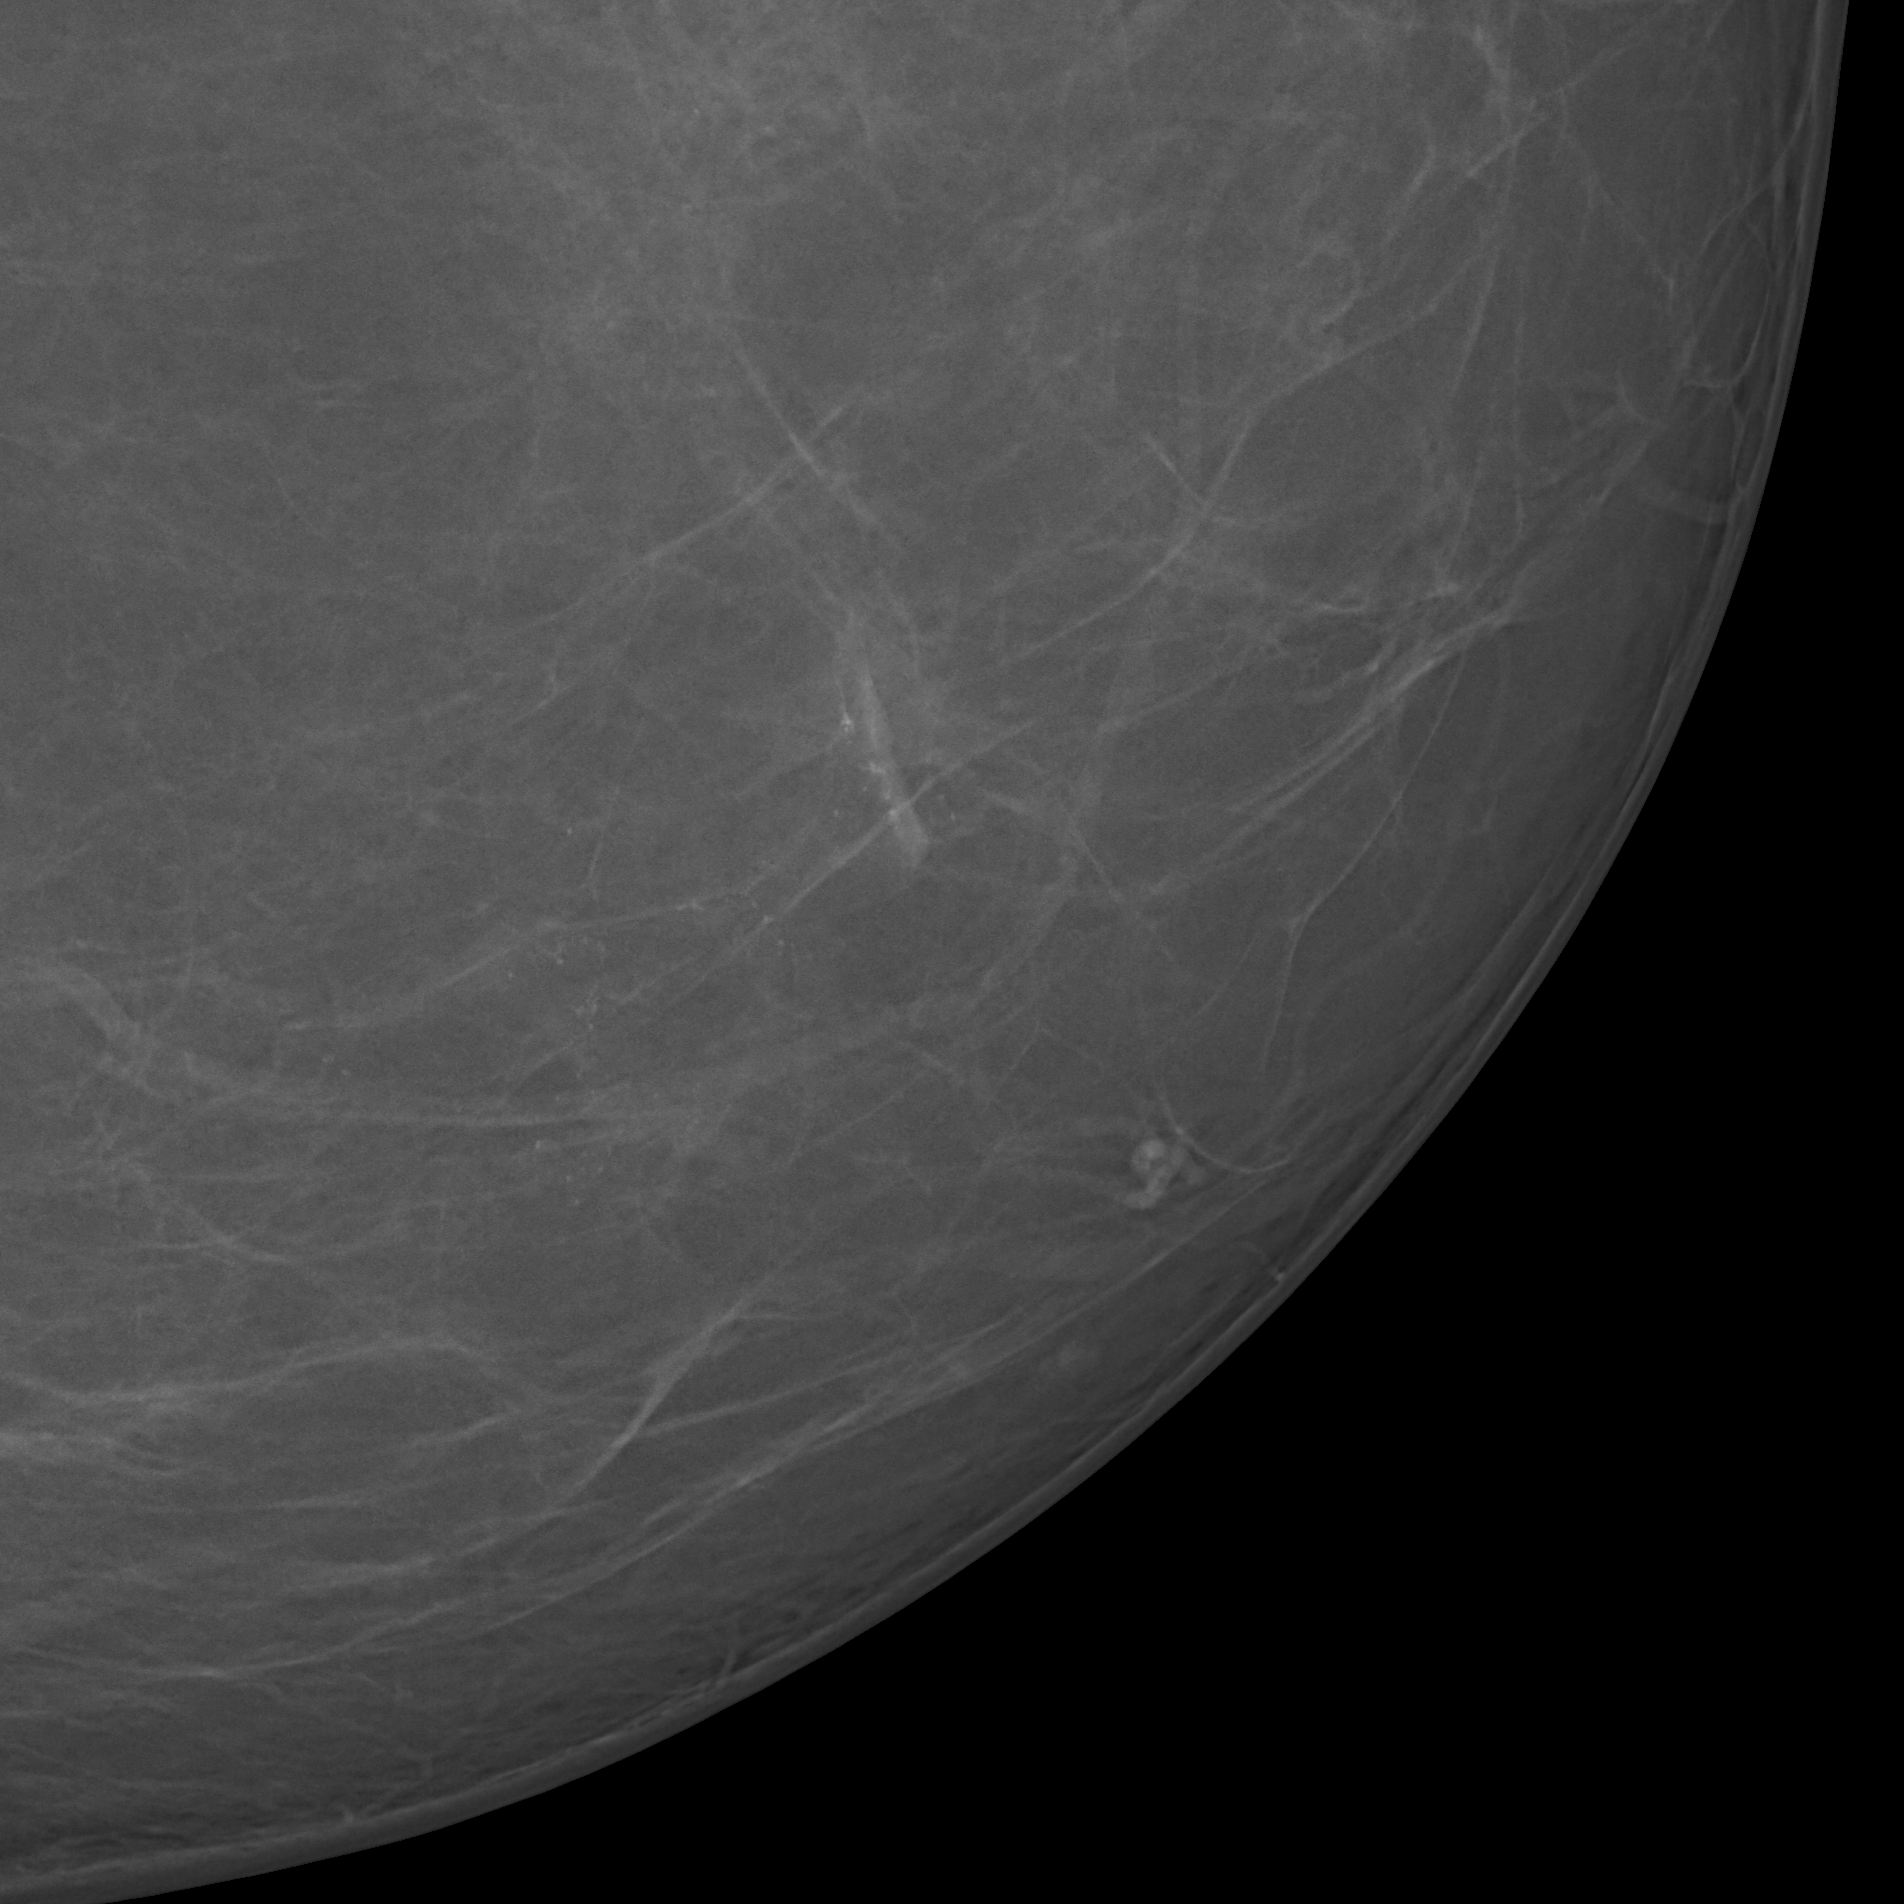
Part of a mammogram, cropped from the full view.
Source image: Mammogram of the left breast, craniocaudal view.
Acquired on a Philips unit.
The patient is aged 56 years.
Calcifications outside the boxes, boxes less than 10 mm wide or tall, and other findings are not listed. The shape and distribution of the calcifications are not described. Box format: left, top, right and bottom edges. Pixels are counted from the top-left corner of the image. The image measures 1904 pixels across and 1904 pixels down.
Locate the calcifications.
Marked: microcalcifications, at {"left": 263, "top": 621, "right": 1035, "bottom": 1240}.